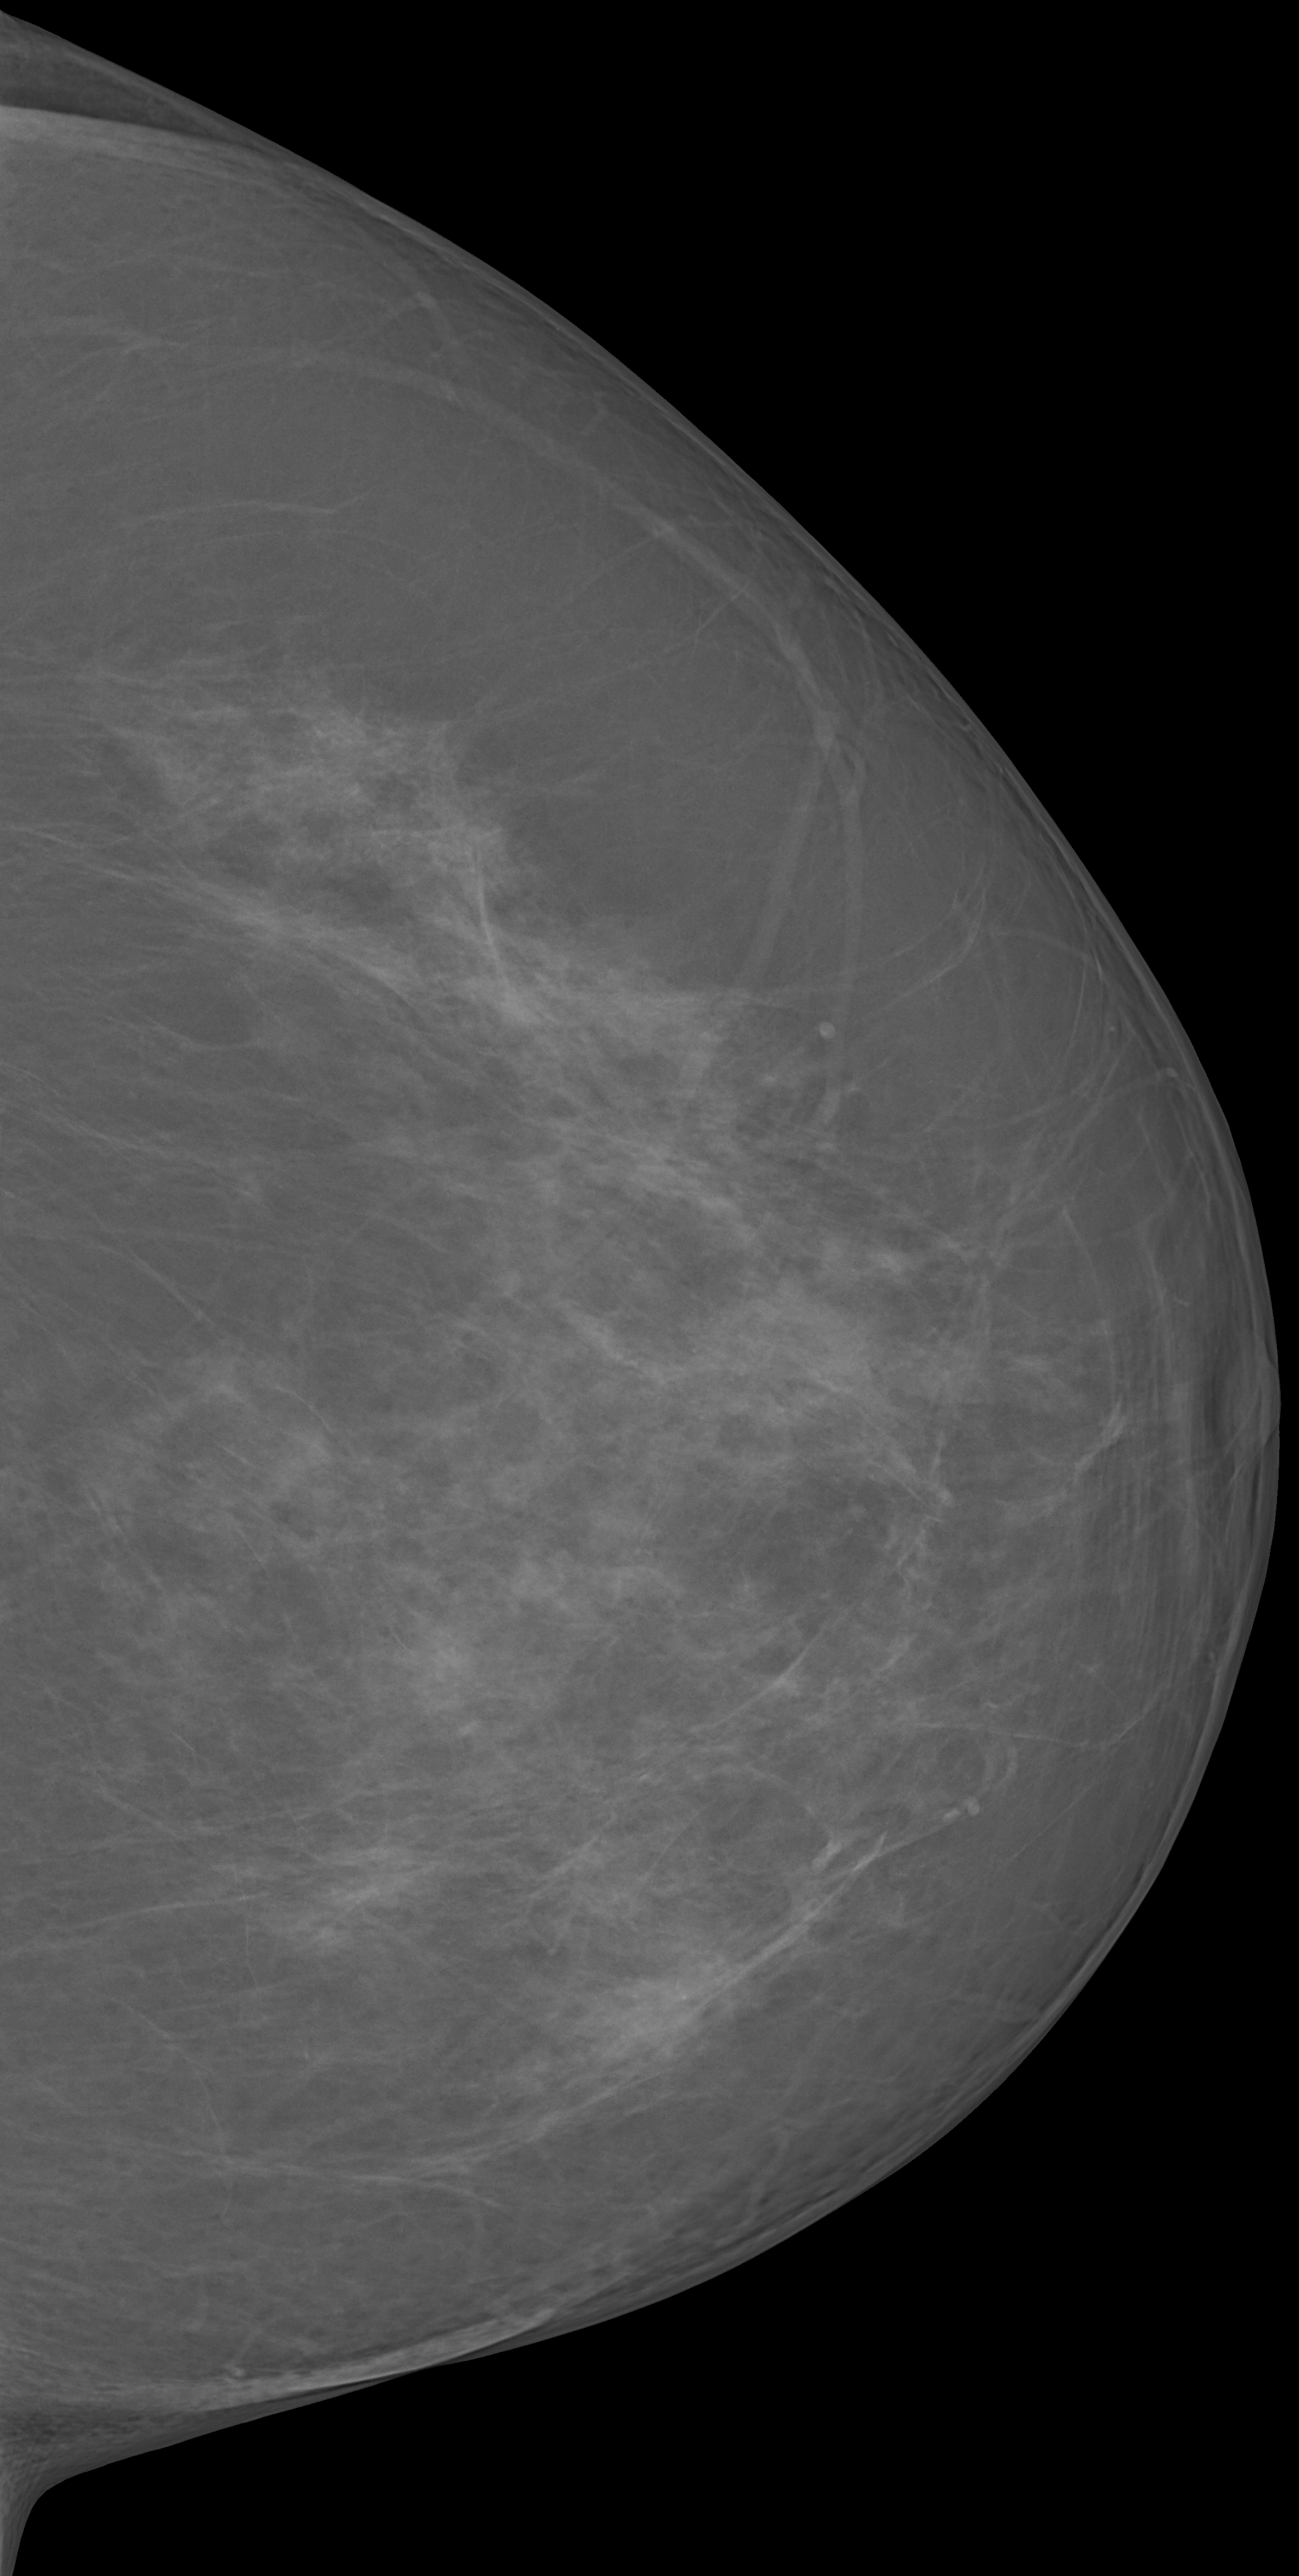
Left craniocaudal mammogram.
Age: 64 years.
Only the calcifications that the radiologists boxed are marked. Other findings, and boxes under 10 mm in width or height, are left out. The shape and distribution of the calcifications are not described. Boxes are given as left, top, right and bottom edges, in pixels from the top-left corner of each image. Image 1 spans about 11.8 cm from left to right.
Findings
Calcifications are marked in image 1 (one box): (left=554, top=1957, right=748, bottom=2086).
The box measures about 18 x 12 mm (width x height).
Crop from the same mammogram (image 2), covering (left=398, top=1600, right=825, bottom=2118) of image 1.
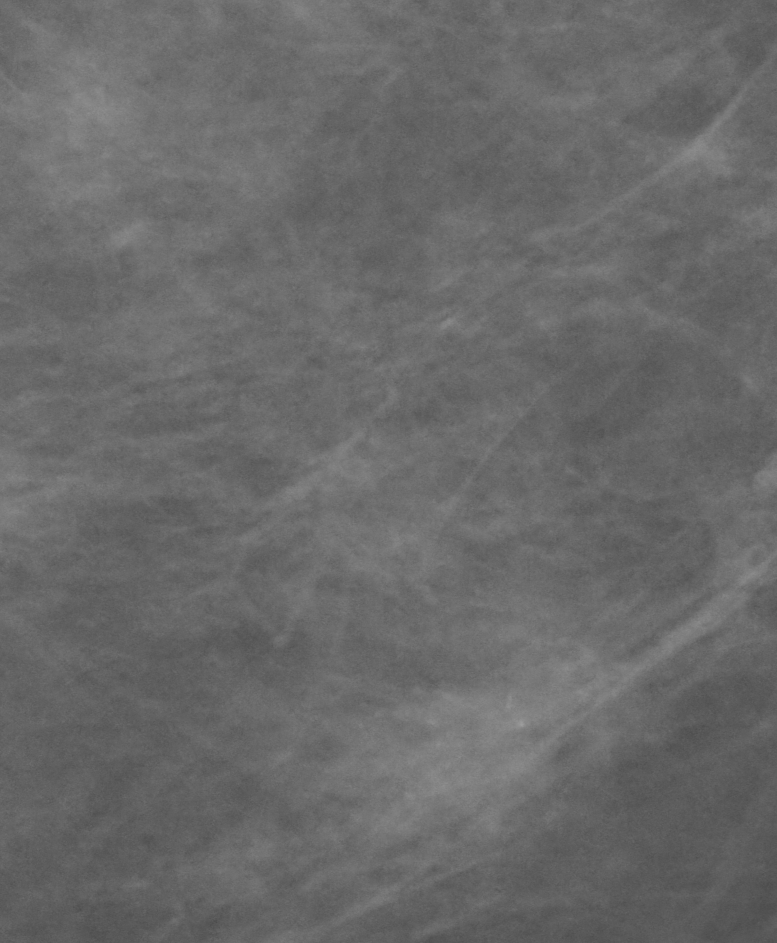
Marked in image 2: calcifications, at (left=284, top=651, right=637, bottom=886).